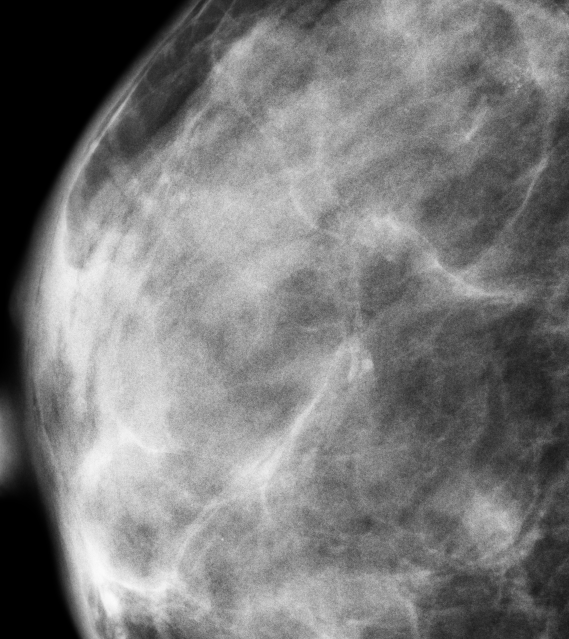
Part of a mammogram, cropped from the full view.
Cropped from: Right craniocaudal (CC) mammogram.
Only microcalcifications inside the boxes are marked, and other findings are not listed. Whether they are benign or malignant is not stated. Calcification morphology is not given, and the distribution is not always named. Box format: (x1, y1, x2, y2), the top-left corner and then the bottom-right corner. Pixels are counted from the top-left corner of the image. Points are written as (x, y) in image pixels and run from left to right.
Marked: a cluster of microcalcifications, at (484, 55, 548, 102).
6 individual microcalcifications are marked: (504, 82), (511, 80), (516, 90), (517, 78), (519, 86), (527, 69).